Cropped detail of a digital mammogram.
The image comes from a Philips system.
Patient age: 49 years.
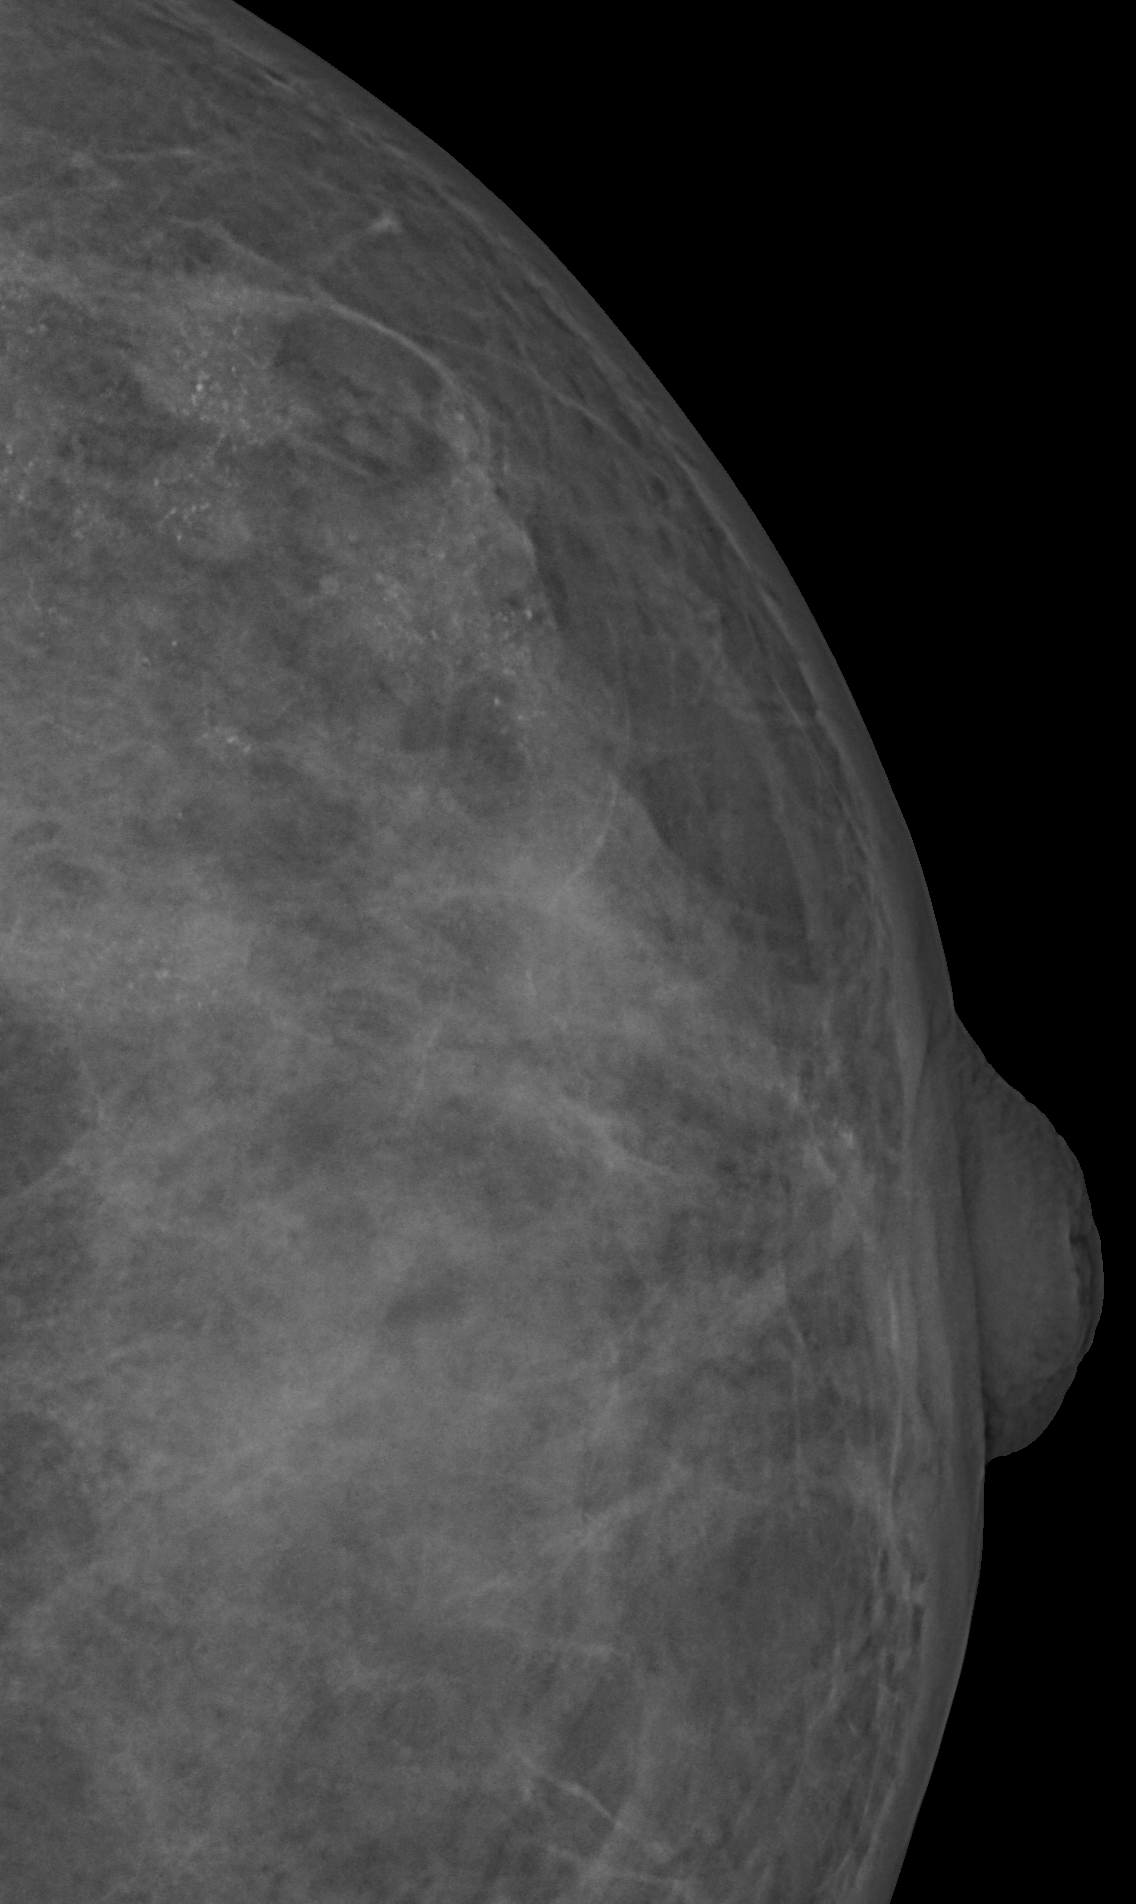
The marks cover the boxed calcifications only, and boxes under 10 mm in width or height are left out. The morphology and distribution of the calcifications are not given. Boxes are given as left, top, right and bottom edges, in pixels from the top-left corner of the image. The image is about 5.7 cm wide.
Marked: microcalcifications, at {"left": 10, "top": 233, "right": 878, "bottom": 1203}.
The box measures about 43 x 48 mm (width x height).